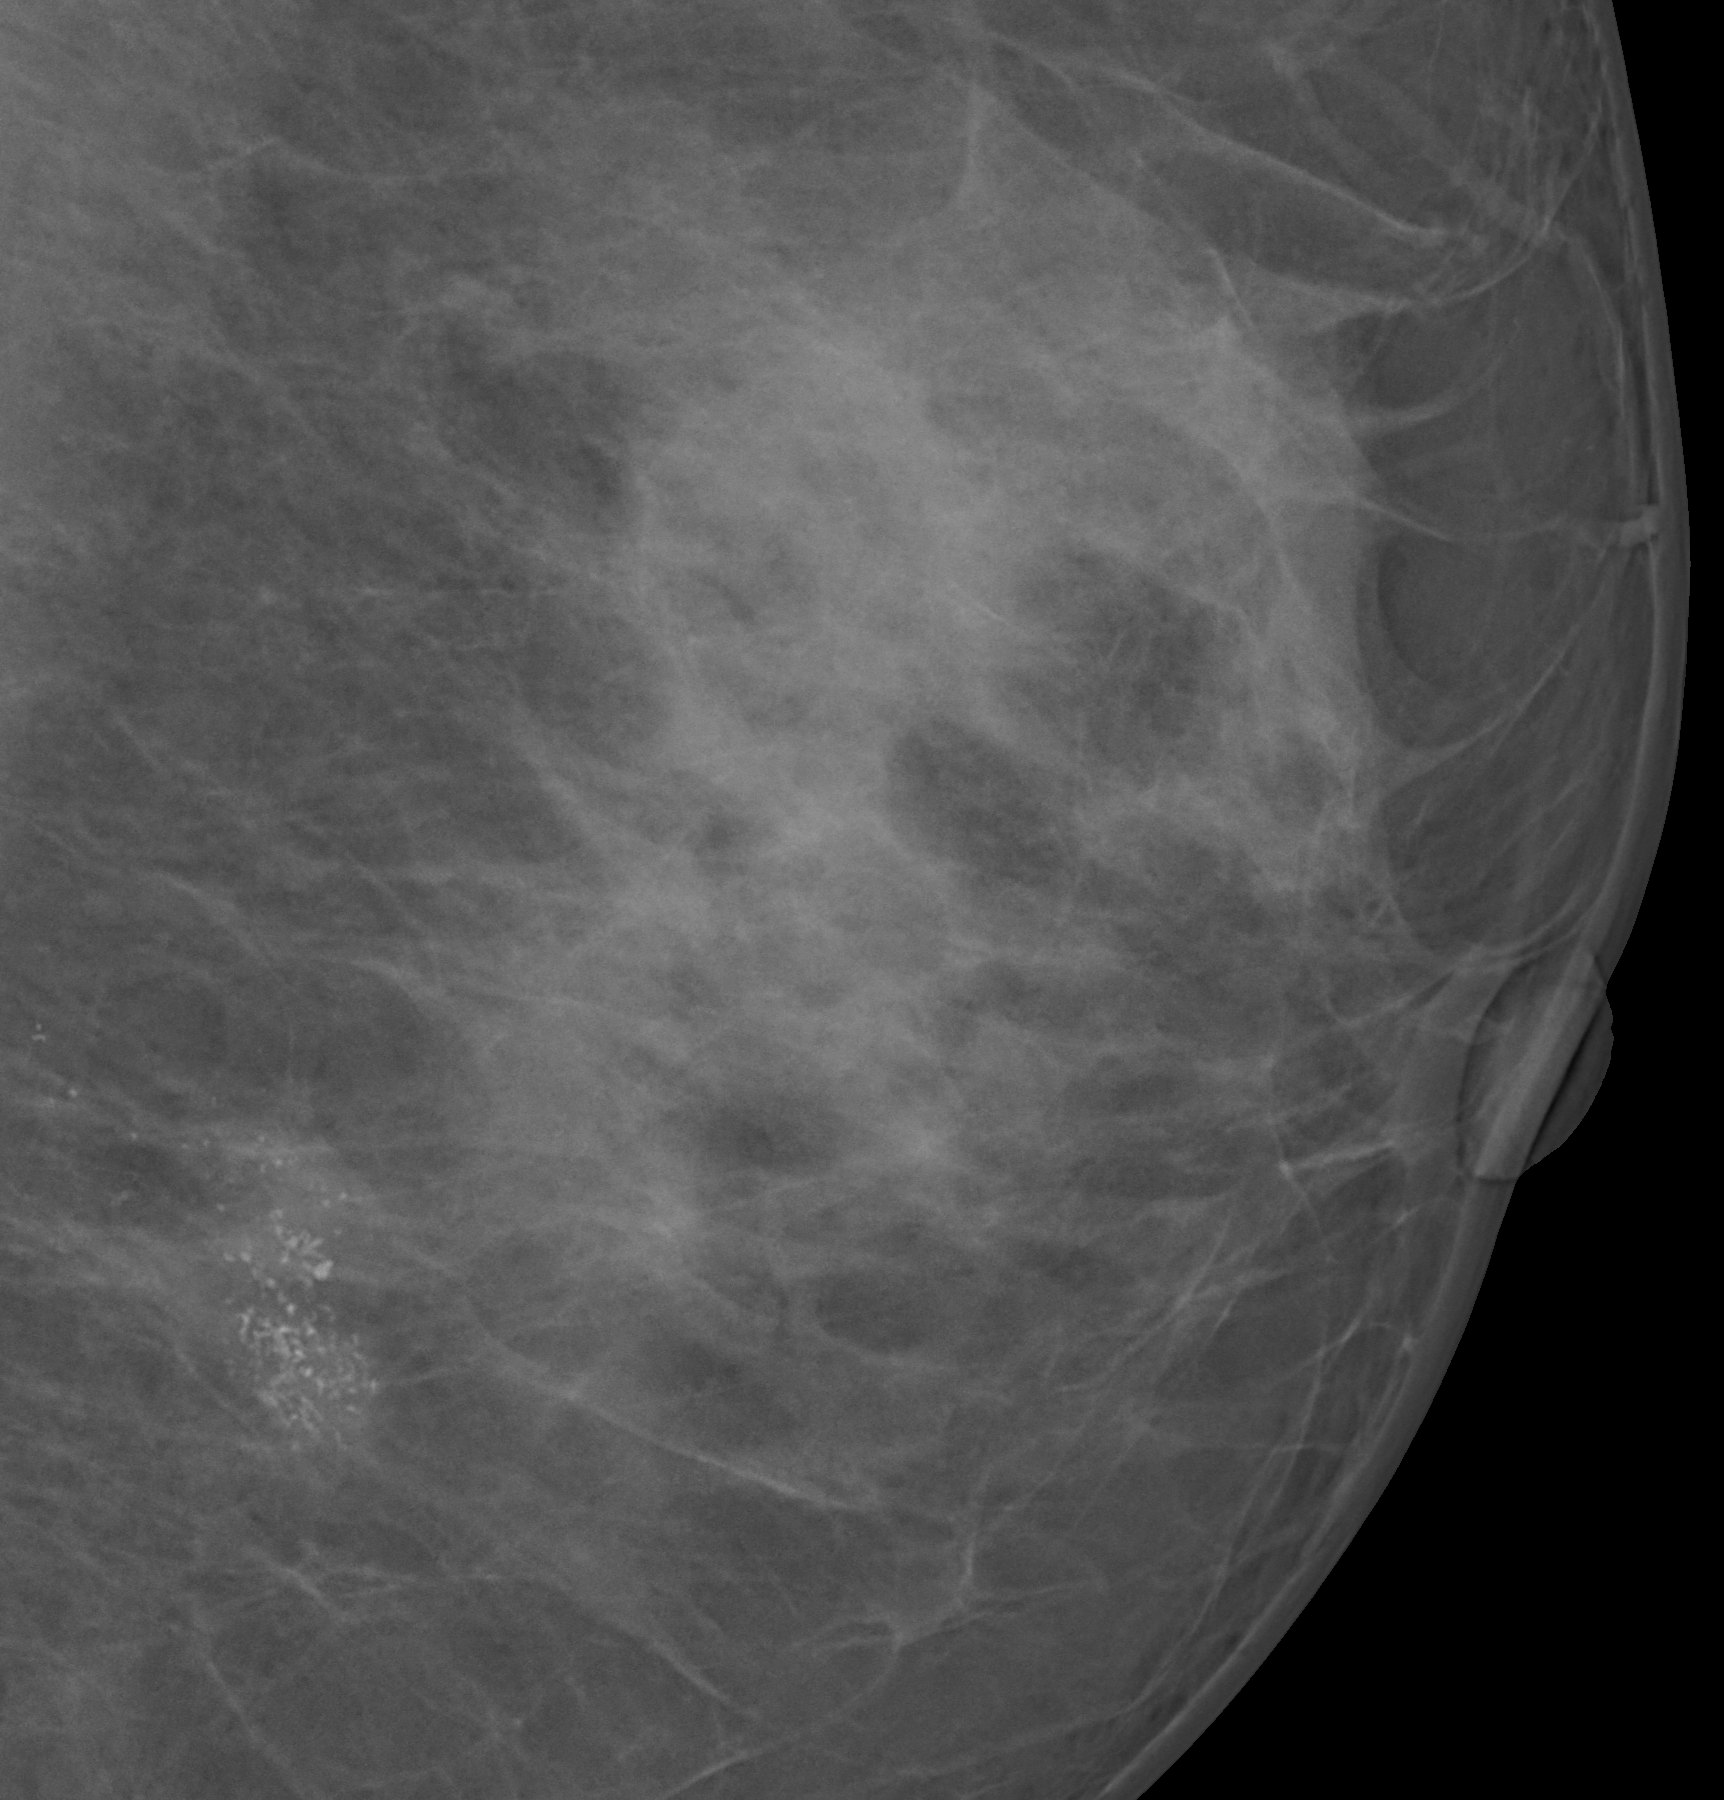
Close-up crop from a mammogram.
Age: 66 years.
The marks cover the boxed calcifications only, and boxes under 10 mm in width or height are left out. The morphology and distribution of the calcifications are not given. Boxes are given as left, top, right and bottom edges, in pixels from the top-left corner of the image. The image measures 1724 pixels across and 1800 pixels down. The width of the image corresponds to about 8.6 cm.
Marked: microcalcifications, at {"left": 14, "top": 1012, "right": 401, "bottom": 1475}.
The box measures about 19 x 23 mm (width x height).